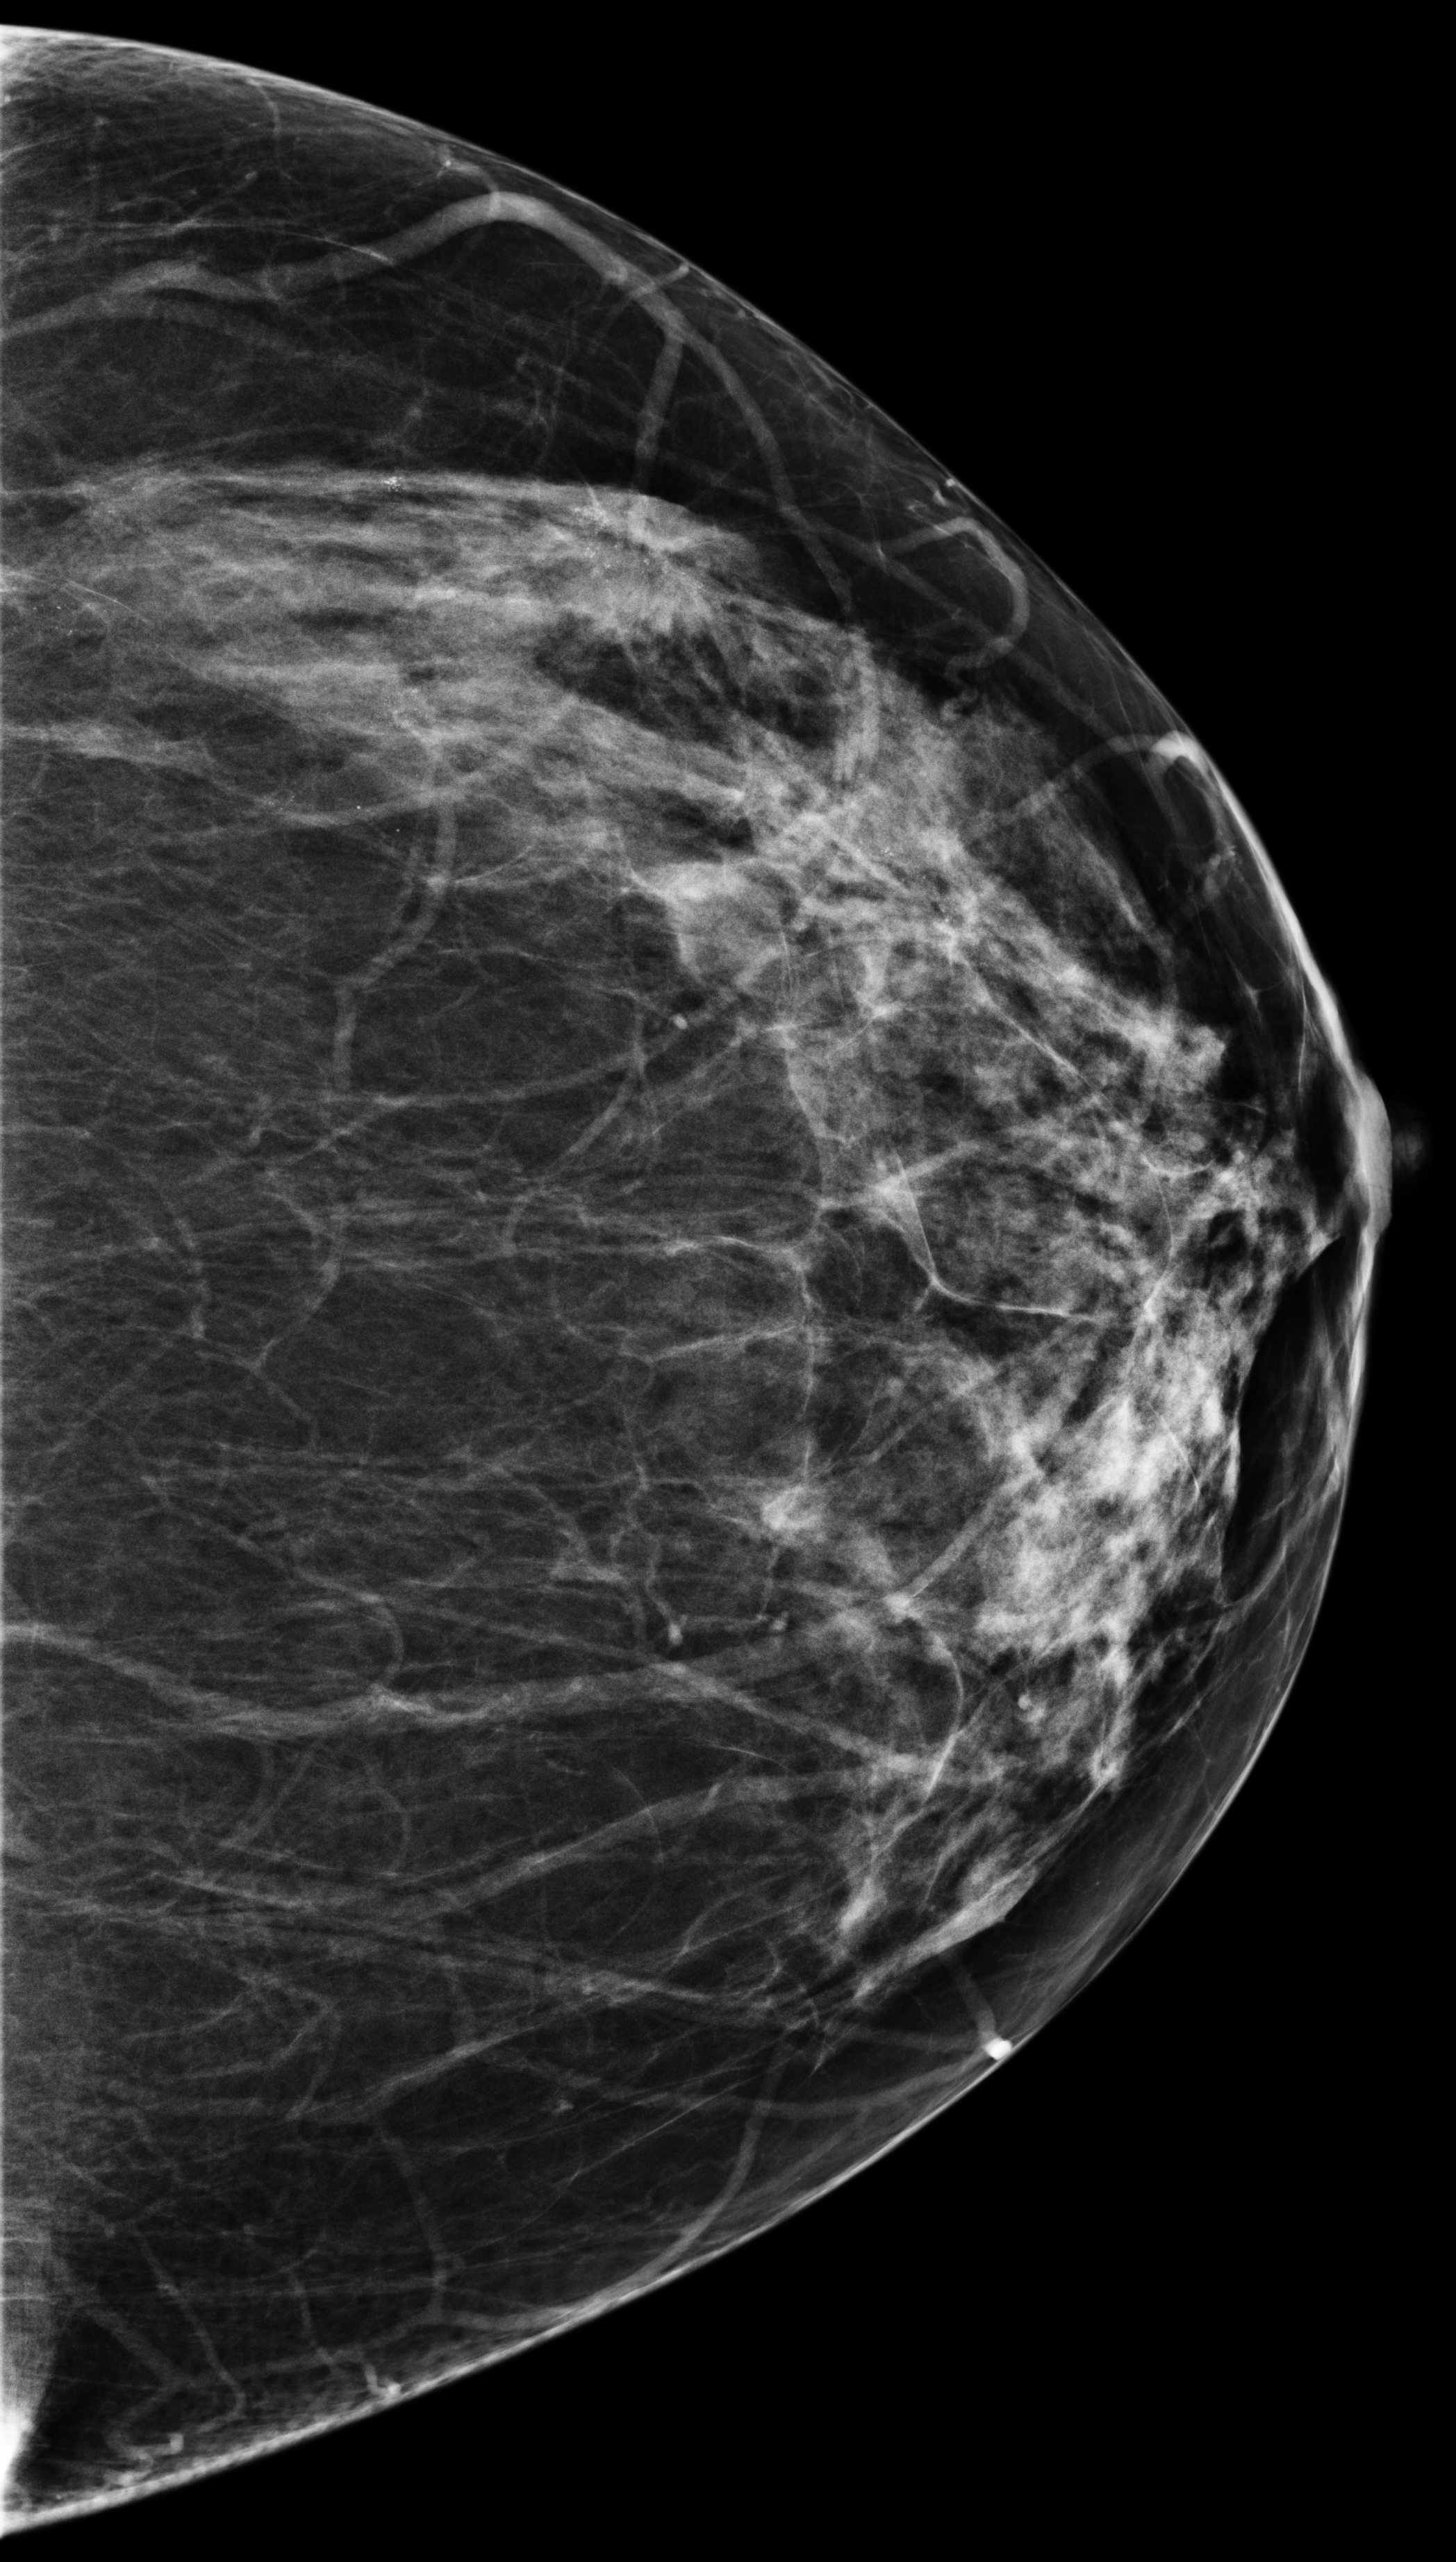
Digital mammography, left breast, craniocaudal projection.
The image comes from a Hologic system.
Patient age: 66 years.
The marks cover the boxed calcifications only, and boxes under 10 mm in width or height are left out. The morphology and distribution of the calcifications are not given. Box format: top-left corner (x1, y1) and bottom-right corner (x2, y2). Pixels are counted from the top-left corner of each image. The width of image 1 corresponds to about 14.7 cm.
The radiologists marked microcalcifications in image 1: {"x1": 565, "y1": 468, "x2": 719, "y2": 640} and {"x1": 805, "y1": 806, "x2": 993, "y2": 949}.
Size of the boxes: about 16 x 17 mm and 19 x 14 mm (width x height).
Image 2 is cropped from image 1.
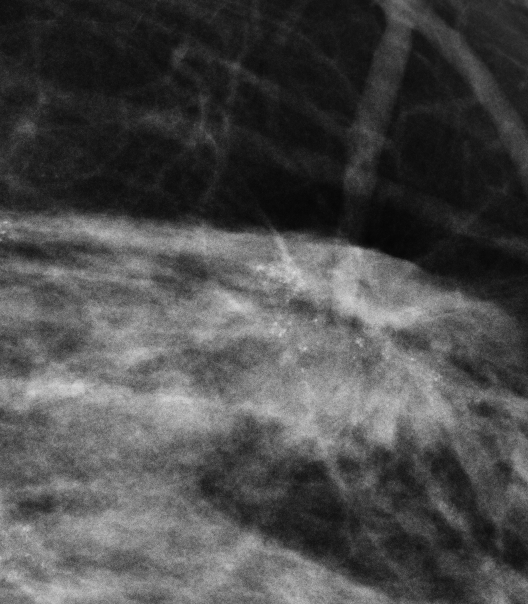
In image 2, one box marks microcalcifications, at {"x1": 242, "y1": 207, "x2": 464, "y2": 455}.
Image 2 contains the first of the boxes listed for image 1.
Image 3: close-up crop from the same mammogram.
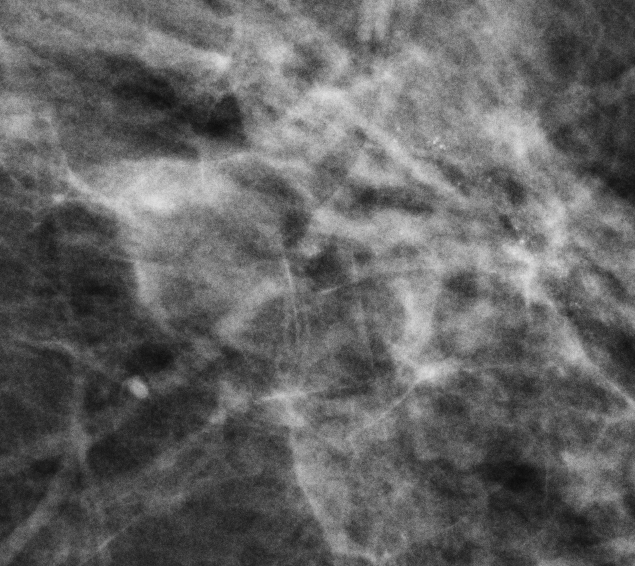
Microcalcifications are marked in image 3 (one box): {"x1": 318, "y1": 77, "x2": 588, "y2": 283}.
Image 3 contains the second of the boxes listed for image 1.